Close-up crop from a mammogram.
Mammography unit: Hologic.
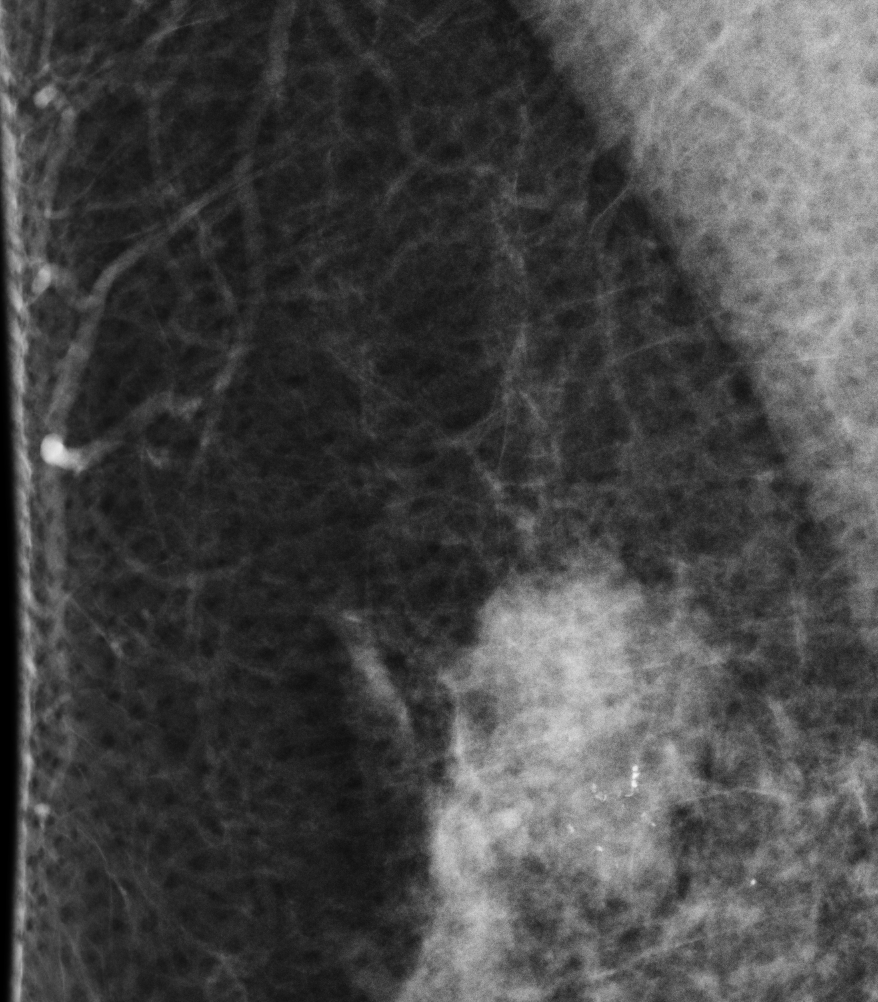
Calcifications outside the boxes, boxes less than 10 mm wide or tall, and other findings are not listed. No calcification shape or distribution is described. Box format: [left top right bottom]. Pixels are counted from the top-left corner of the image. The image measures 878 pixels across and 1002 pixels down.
In the image, one box marks calcifications, at [431 576 722 917].